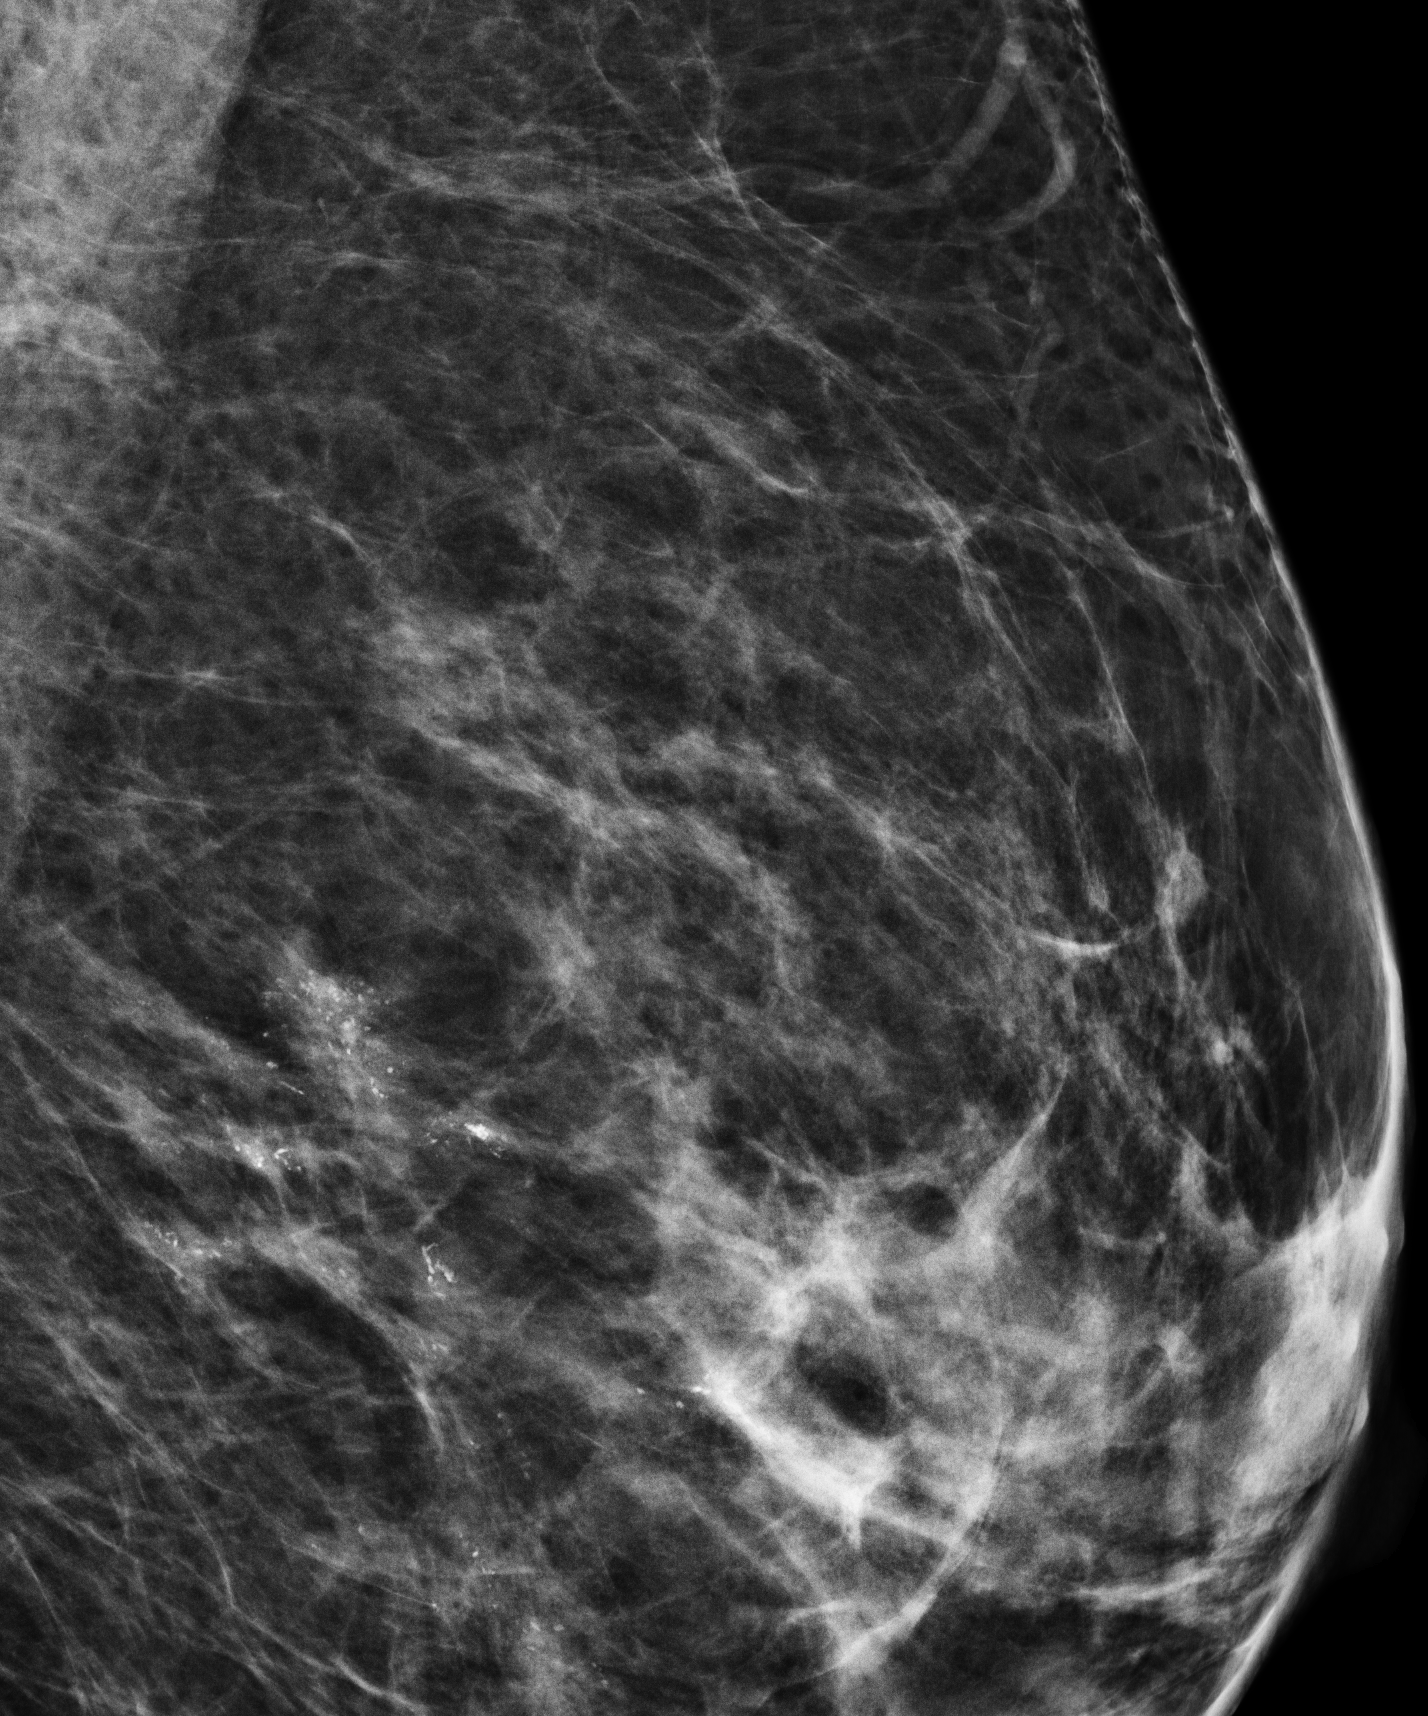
Cropped detail of a digital mammogram.
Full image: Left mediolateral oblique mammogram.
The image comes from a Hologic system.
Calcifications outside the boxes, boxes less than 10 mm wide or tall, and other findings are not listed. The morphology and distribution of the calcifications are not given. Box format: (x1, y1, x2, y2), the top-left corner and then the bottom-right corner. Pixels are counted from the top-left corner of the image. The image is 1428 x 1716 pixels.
In the image, one box marks microcalcifications, at (175, 931, 509, 1385).